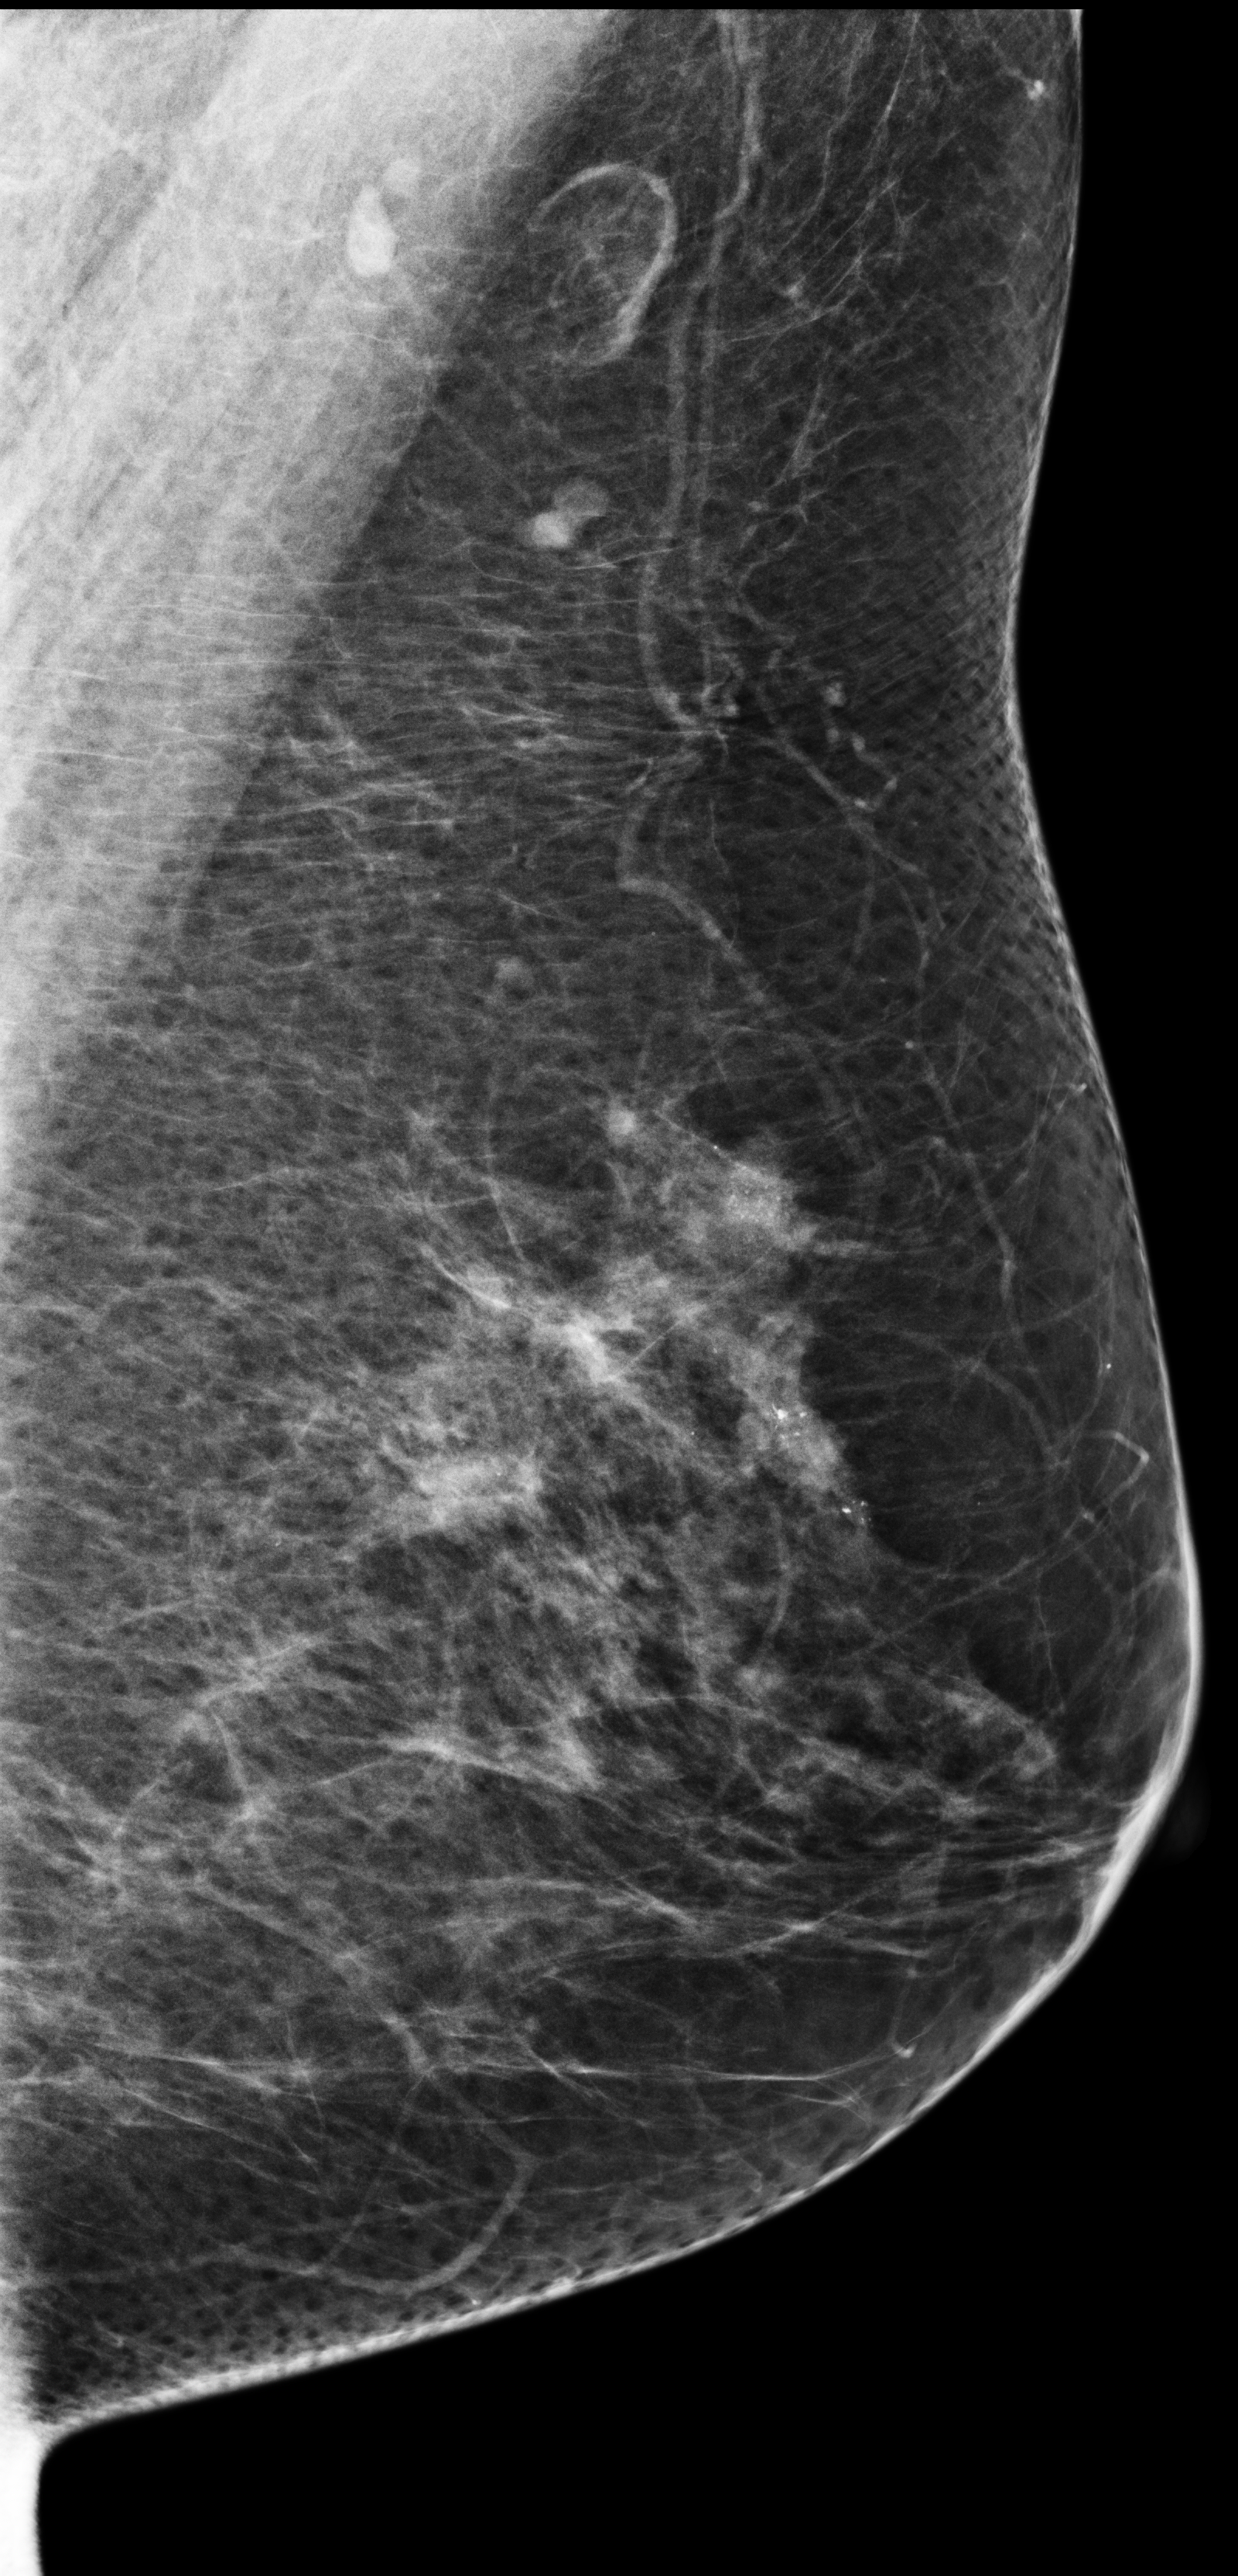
Examination: mammography. Left breast, mediolateral oblique (MLO) view.
The image comes from a Hologic system.
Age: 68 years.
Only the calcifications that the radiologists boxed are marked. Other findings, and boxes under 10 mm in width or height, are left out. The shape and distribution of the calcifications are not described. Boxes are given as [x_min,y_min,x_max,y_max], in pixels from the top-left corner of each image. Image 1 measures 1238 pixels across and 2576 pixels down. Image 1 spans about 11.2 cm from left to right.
In image 1, two boxes mark calcifications, at [692,1115,828,1267] and [707,1349,891,1542].
The boxes measure about 12 x 14 mm and 17 x 17 mm (width x height).
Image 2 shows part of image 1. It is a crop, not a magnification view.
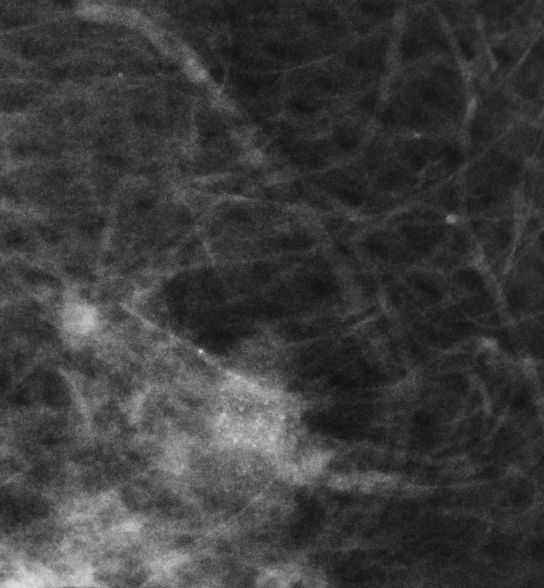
The marked calcifications lie within [170,310,346,506] in image 2.
Image 2 contains the first of the boxes listed for image 1.
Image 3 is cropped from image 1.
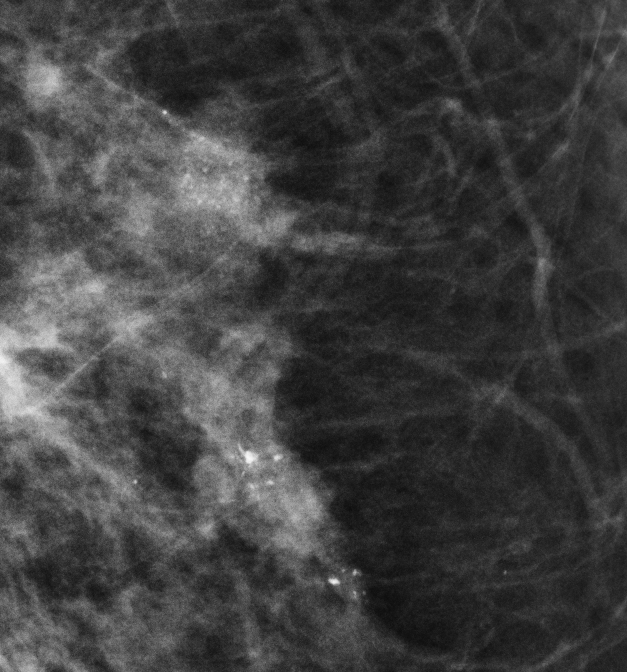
Marked in image 3: calcifications, at [134,71,310,267] and [154,373,391,622].